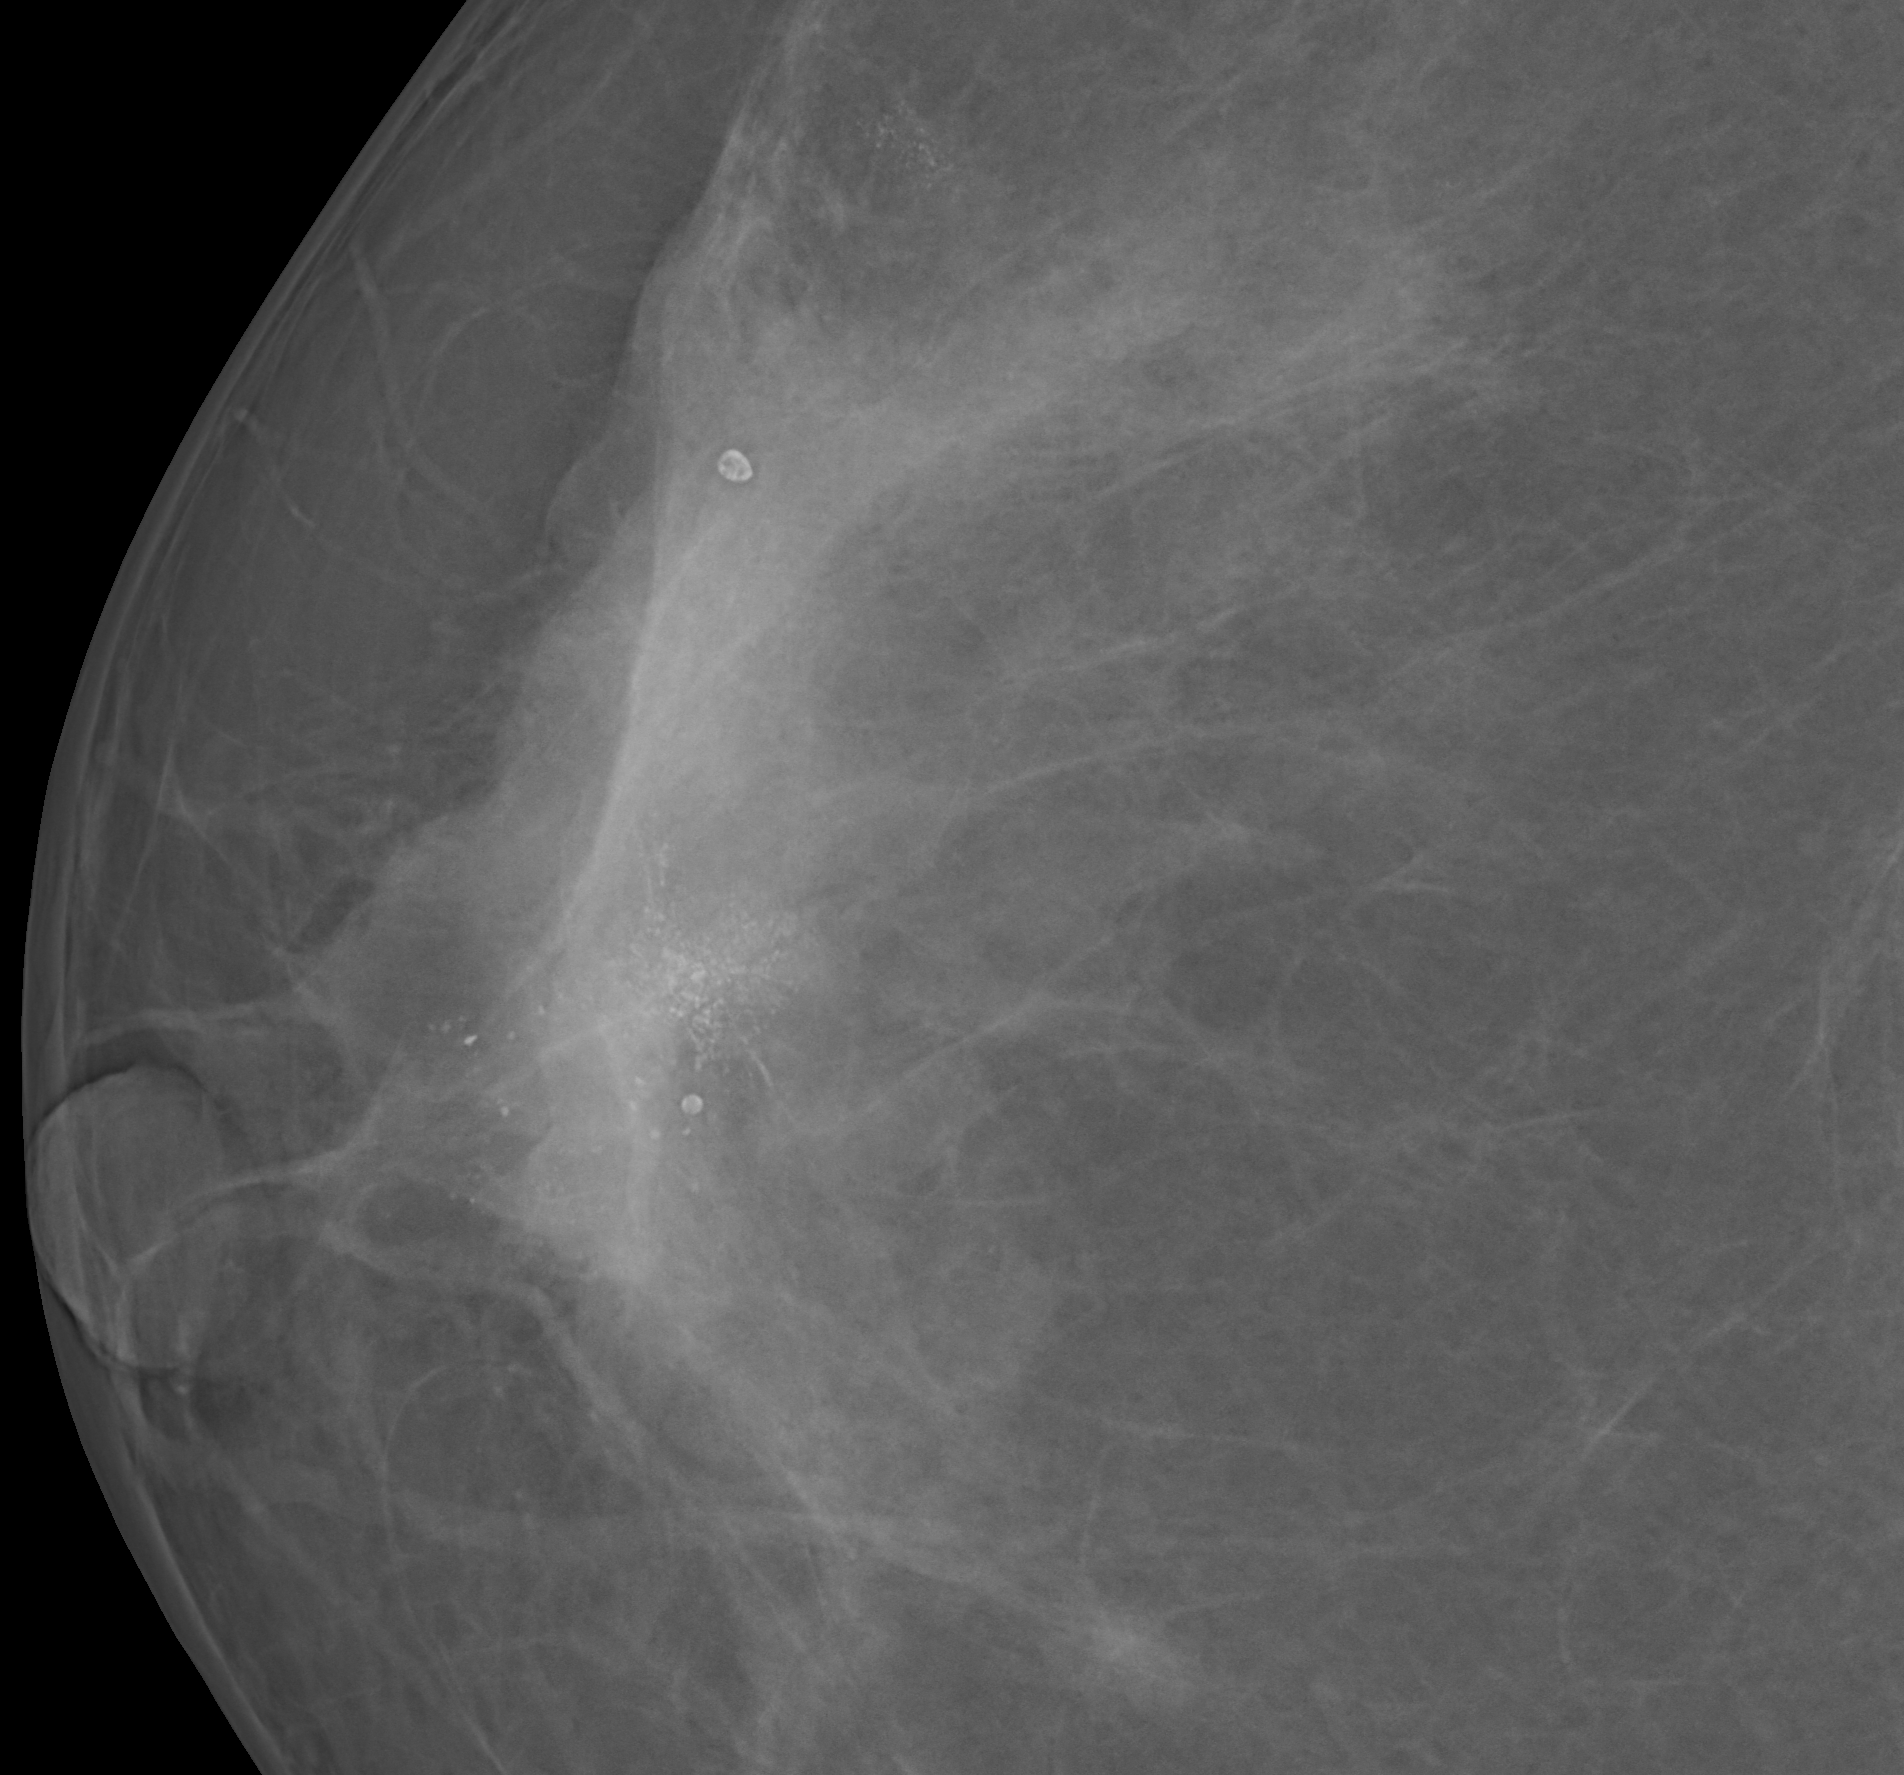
This image is cropped from a mammogram.
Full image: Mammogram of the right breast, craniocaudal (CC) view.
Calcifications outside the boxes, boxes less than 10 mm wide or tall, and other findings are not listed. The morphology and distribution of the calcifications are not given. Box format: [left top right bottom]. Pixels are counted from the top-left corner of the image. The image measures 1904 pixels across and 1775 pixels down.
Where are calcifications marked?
The radiologists marked calcifications: [243 878 855 1306].